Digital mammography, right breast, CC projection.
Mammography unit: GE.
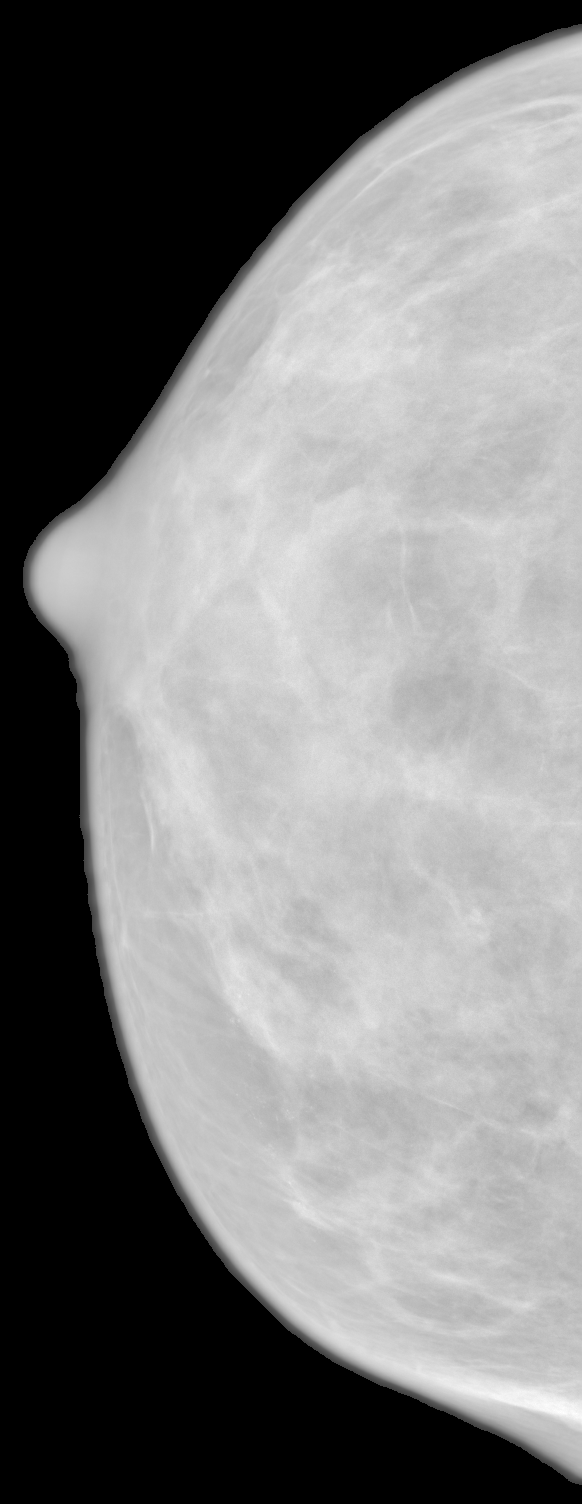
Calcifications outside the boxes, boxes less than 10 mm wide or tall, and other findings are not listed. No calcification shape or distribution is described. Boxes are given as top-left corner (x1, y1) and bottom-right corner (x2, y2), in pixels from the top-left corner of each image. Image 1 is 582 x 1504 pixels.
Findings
The radiologists marked microcalcifications in image 1: (x1=208, y1=965, x2=335, y2=1089).
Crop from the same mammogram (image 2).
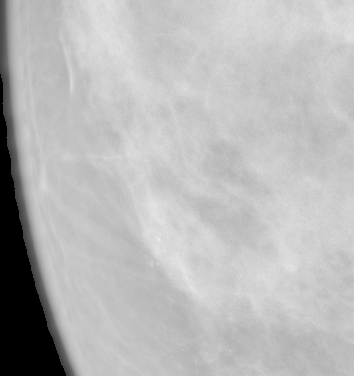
The marked calcifications lie within (x1=127, y1=208, x2=254, y2=332) in image 2.